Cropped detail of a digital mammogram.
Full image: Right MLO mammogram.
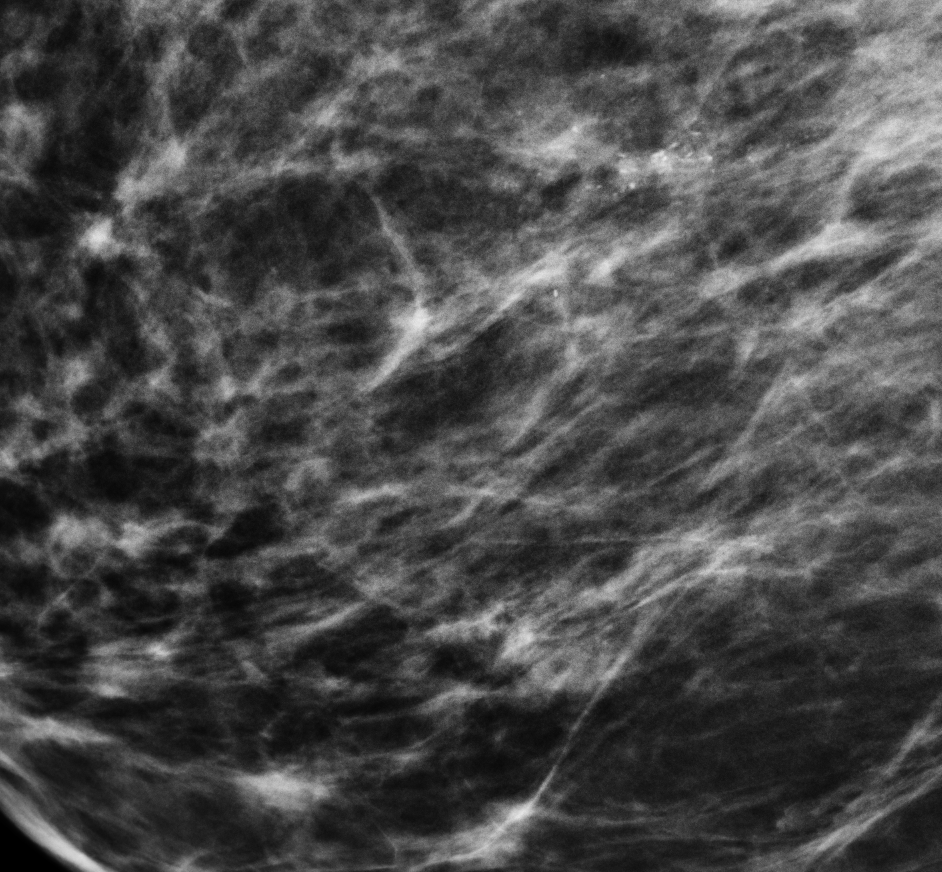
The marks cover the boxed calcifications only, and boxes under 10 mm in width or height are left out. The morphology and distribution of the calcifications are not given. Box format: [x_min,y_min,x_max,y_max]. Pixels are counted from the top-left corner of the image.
{"finding": "calcifications", "boxes": [[504,71,748,257]]}